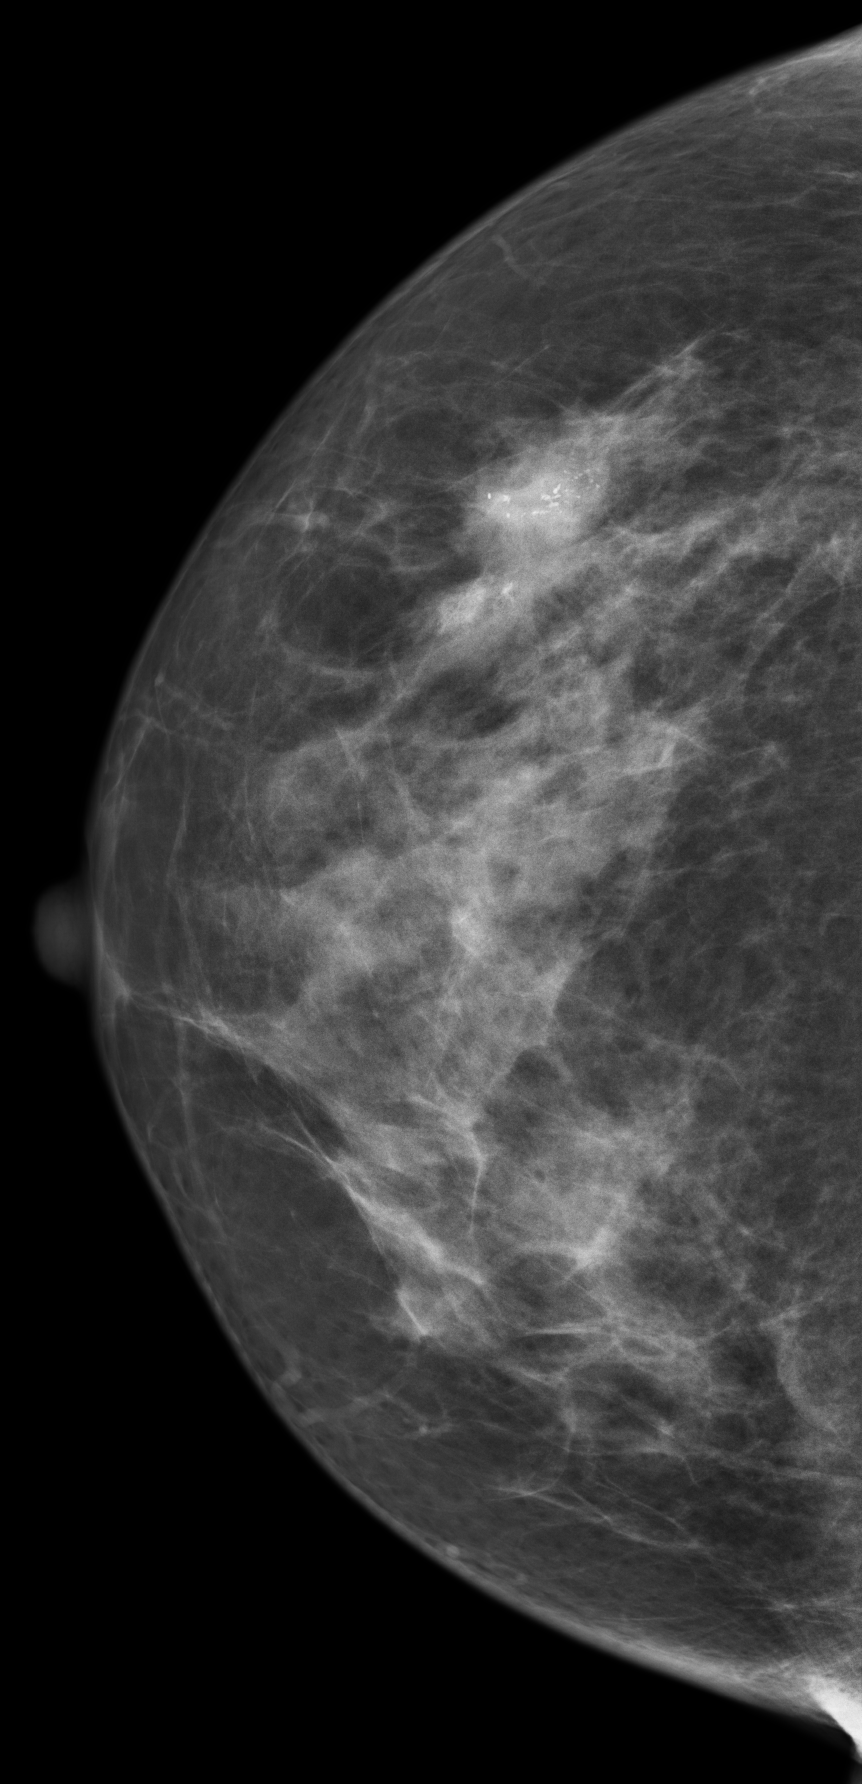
Right craniocaudal (CC) mammogram.
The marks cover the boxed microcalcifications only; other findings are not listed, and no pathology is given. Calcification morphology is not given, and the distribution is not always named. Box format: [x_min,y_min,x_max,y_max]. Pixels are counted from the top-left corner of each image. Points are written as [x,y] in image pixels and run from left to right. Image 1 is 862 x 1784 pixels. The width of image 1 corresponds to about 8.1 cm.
In image 1, one box marks microcalcifications, at [471,440,620,531].
The box measures about 14 x 9 mm (width x height).
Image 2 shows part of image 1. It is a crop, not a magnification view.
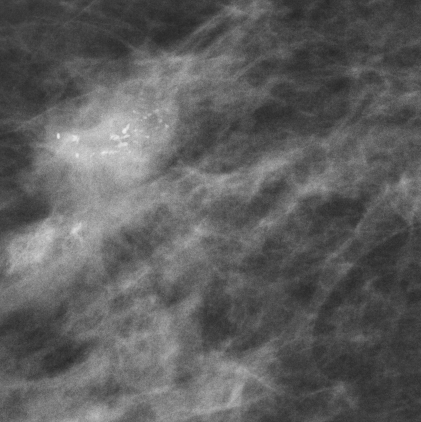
Microcalcifications are marked in image 2 (one box): [40,80,189,171].
The radiologists marked 15 calcifications individually in image 2, at [58,136], [75,138], [77,155], [103,152], [115,137], [124,130], [125,144], [134,111], [136,130], [145,117], [147,136], [149,114], [157,110], [160,120], [166,126].